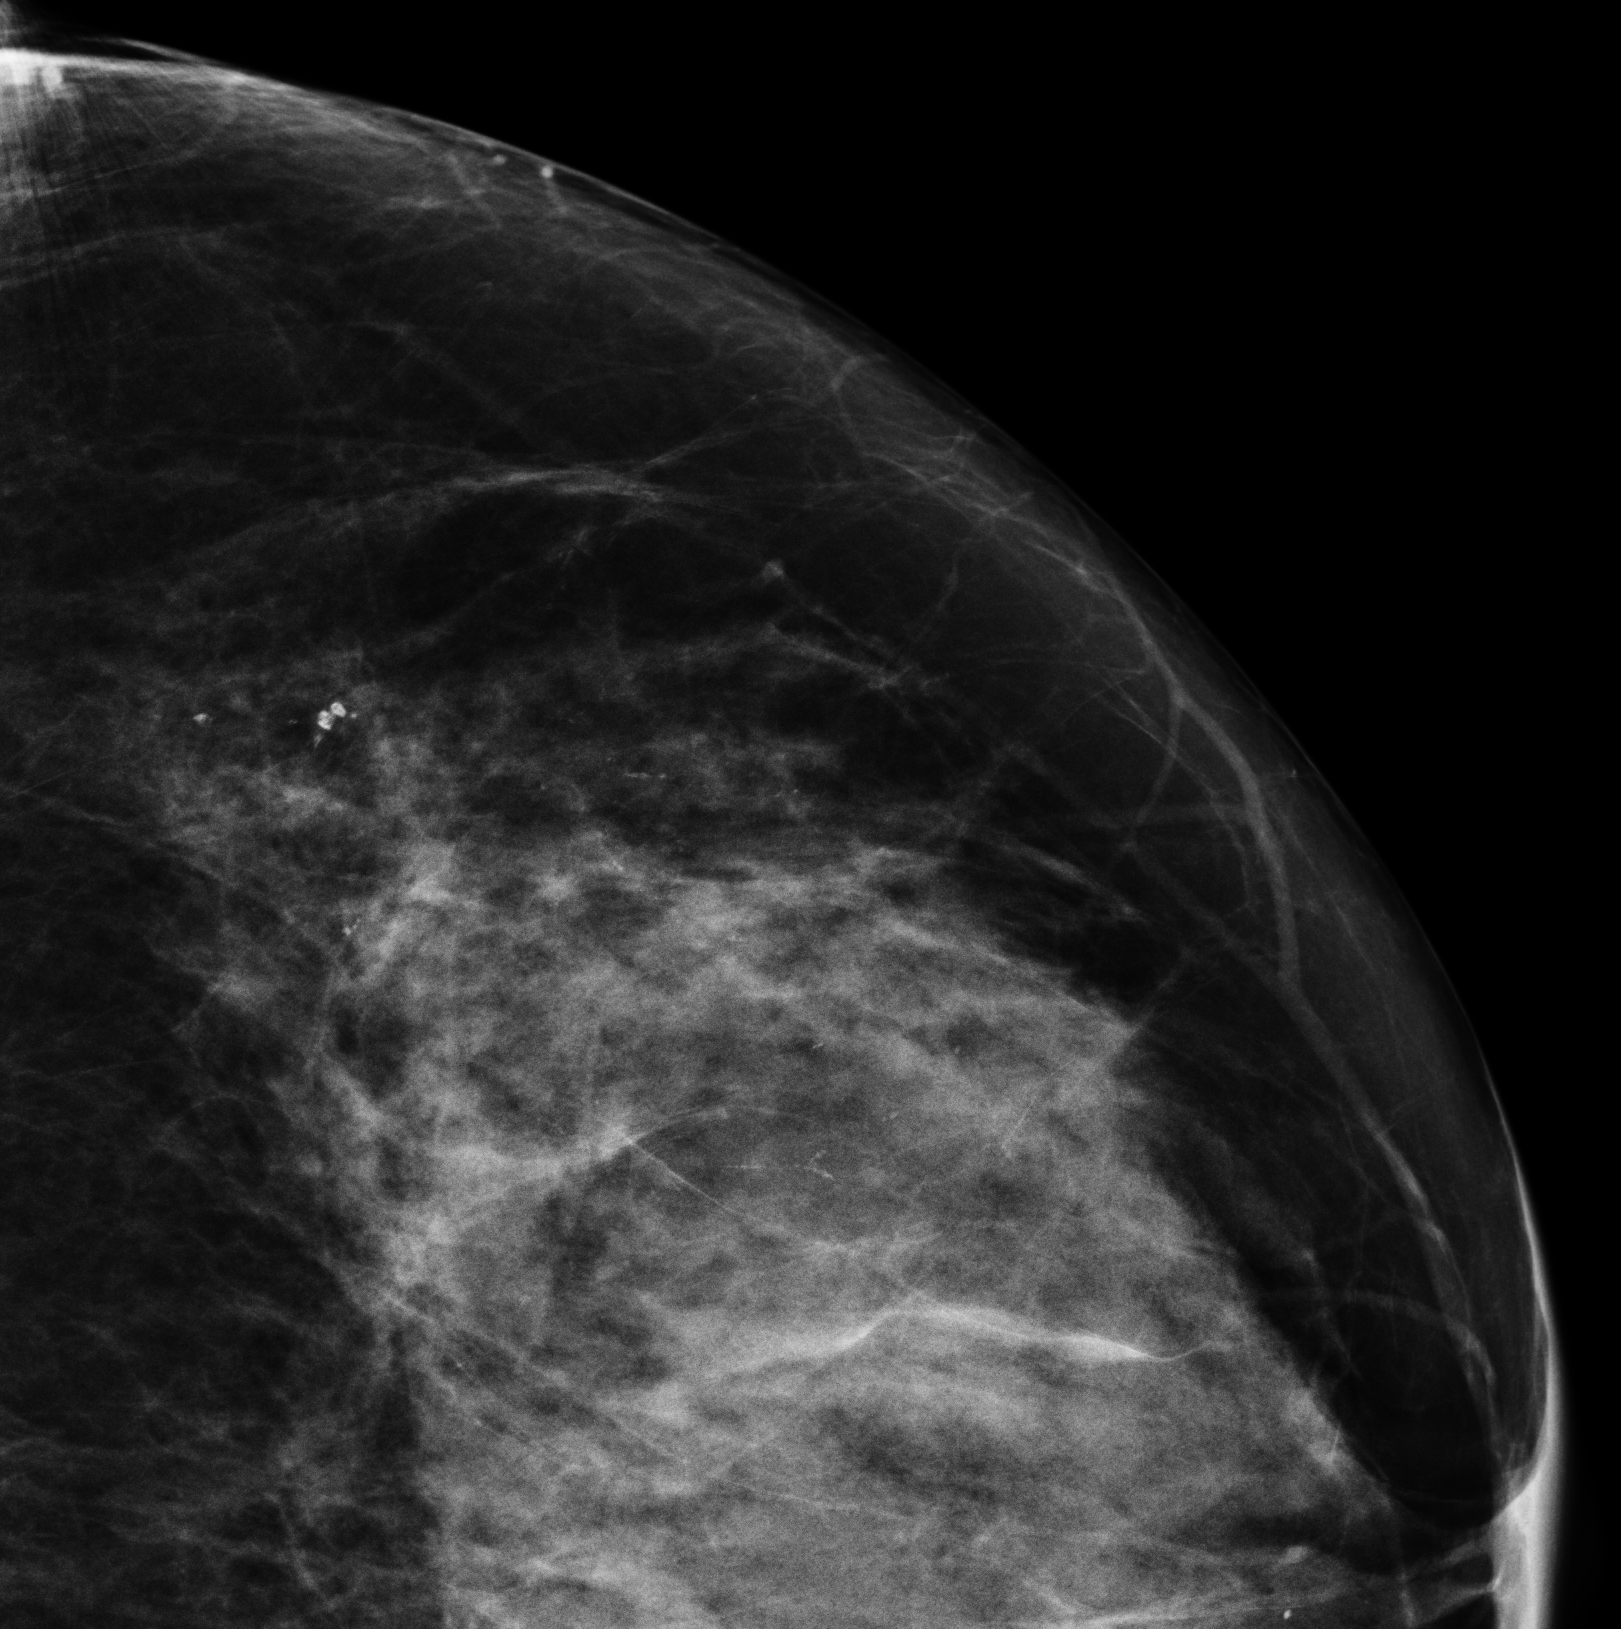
Close-up crop from a mammogram.
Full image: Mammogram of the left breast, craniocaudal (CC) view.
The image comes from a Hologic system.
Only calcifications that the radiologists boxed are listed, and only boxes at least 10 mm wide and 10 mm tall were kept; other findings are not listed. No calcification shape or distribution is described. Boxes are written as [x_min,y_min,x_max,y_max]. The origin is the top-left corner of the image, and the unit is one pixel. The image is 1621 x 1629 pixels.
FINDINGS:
In the image, one box marks calcifications, at [504,717,1003,1188].